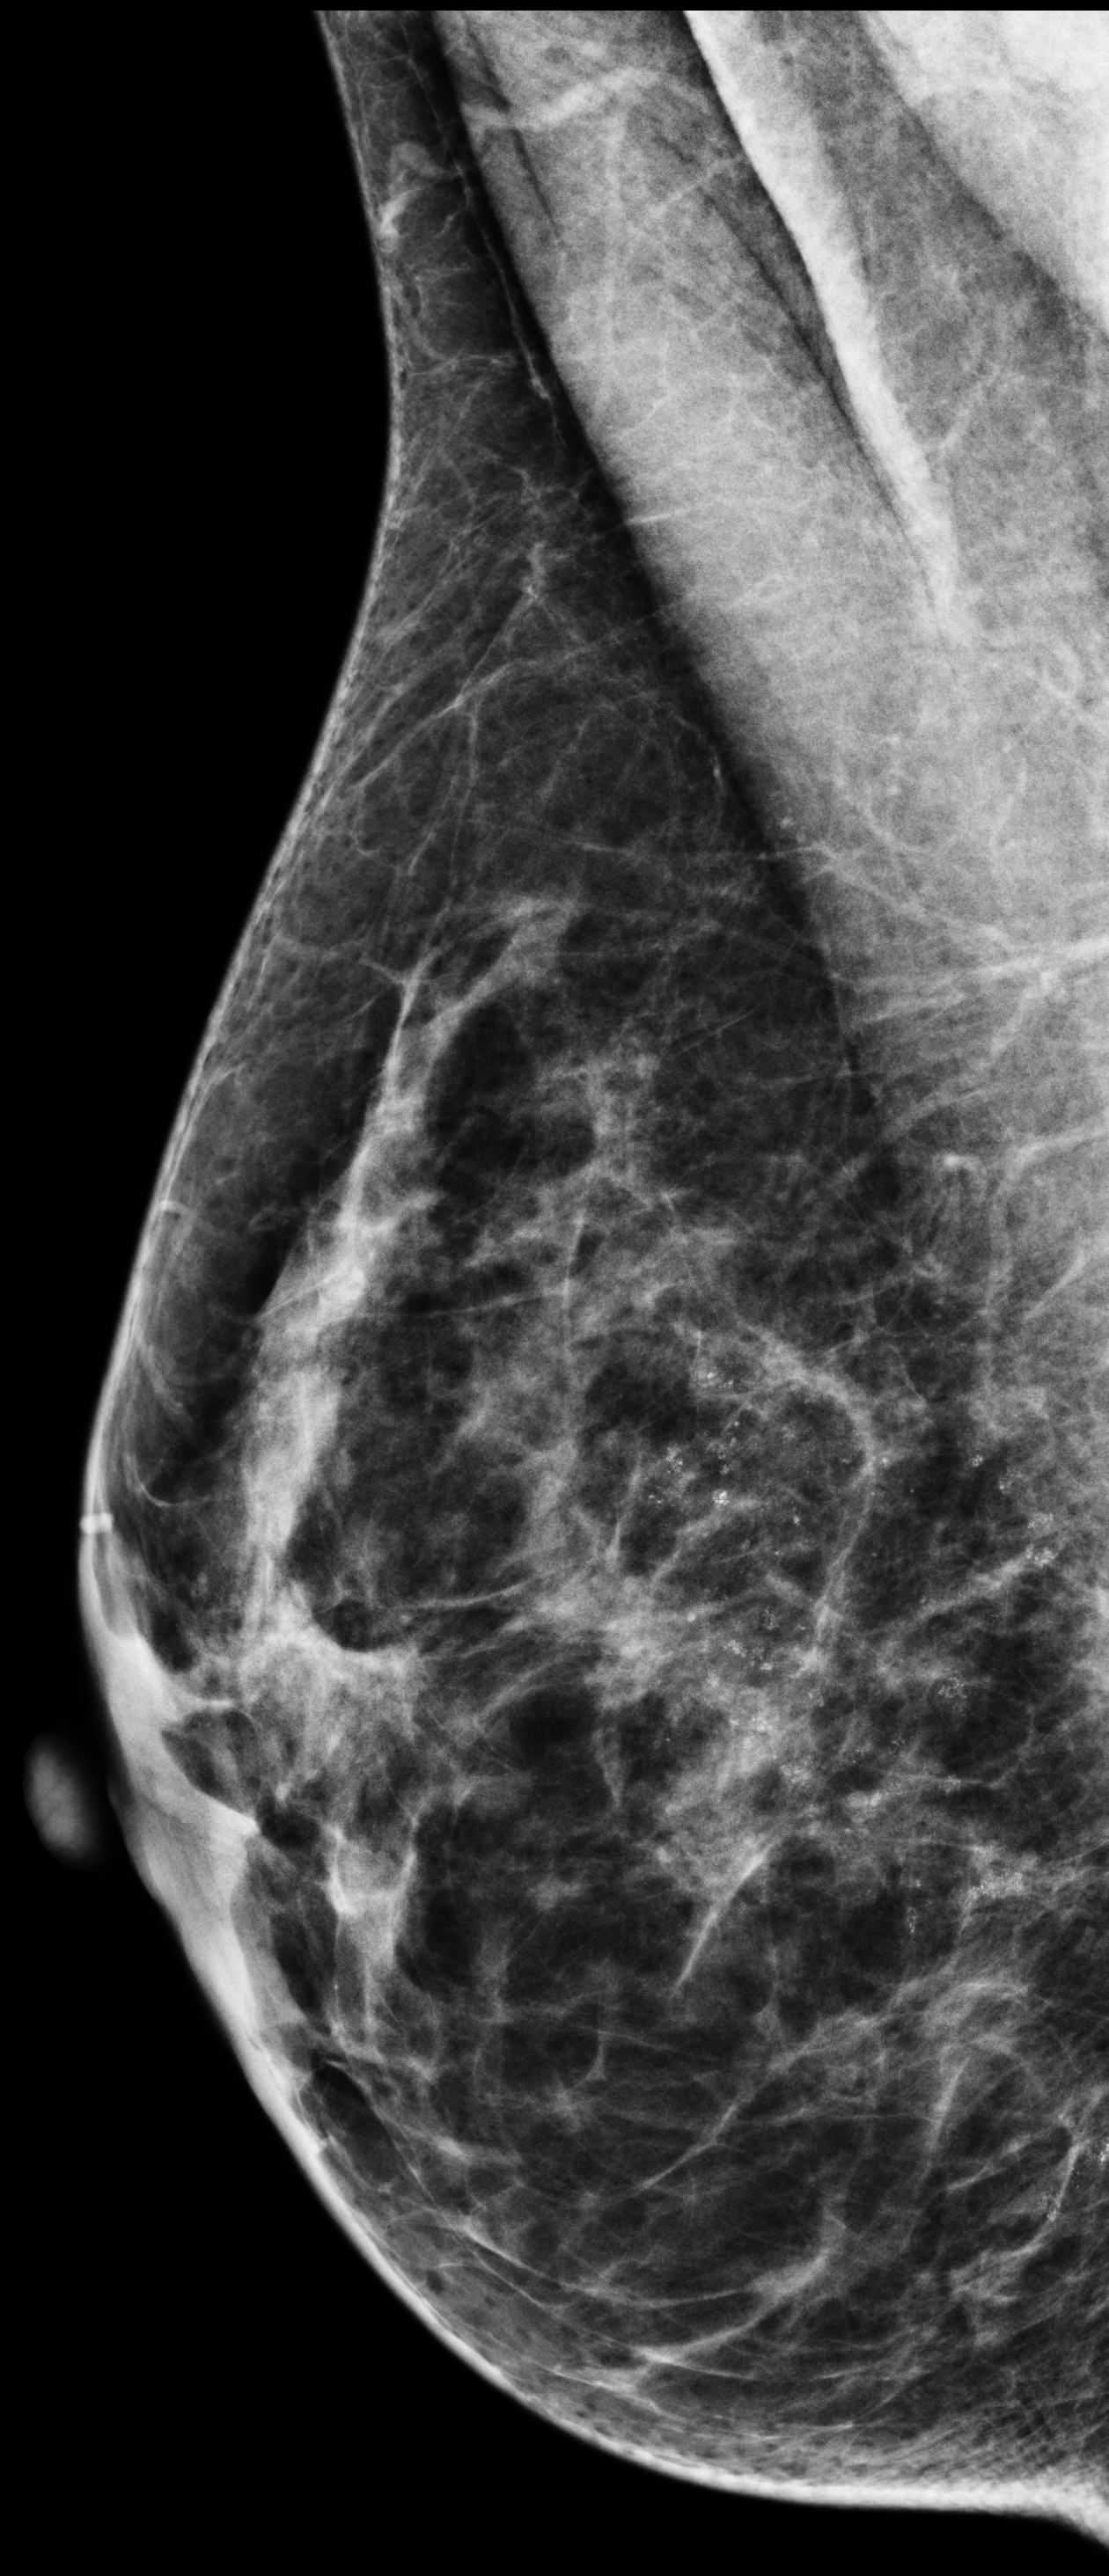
Right mediolateral oblique mammogram.
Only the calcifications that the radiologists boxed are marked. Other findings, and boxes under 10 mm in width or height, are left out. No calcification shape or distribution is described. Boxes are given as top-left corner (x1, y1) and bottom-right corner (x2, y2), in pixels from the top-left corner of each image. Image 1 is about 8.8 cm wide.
Marked in image 1: microcalcifications, at {"x1": 599, "y1": 1286, "x2": 1079, "y2": 1839} and {"x1": 957, "y1": 2032, "x2": 1109, "y2": 2199}.
Size of the boxes: about 38 x 44 mm and 12 x 13 mm (width x height).
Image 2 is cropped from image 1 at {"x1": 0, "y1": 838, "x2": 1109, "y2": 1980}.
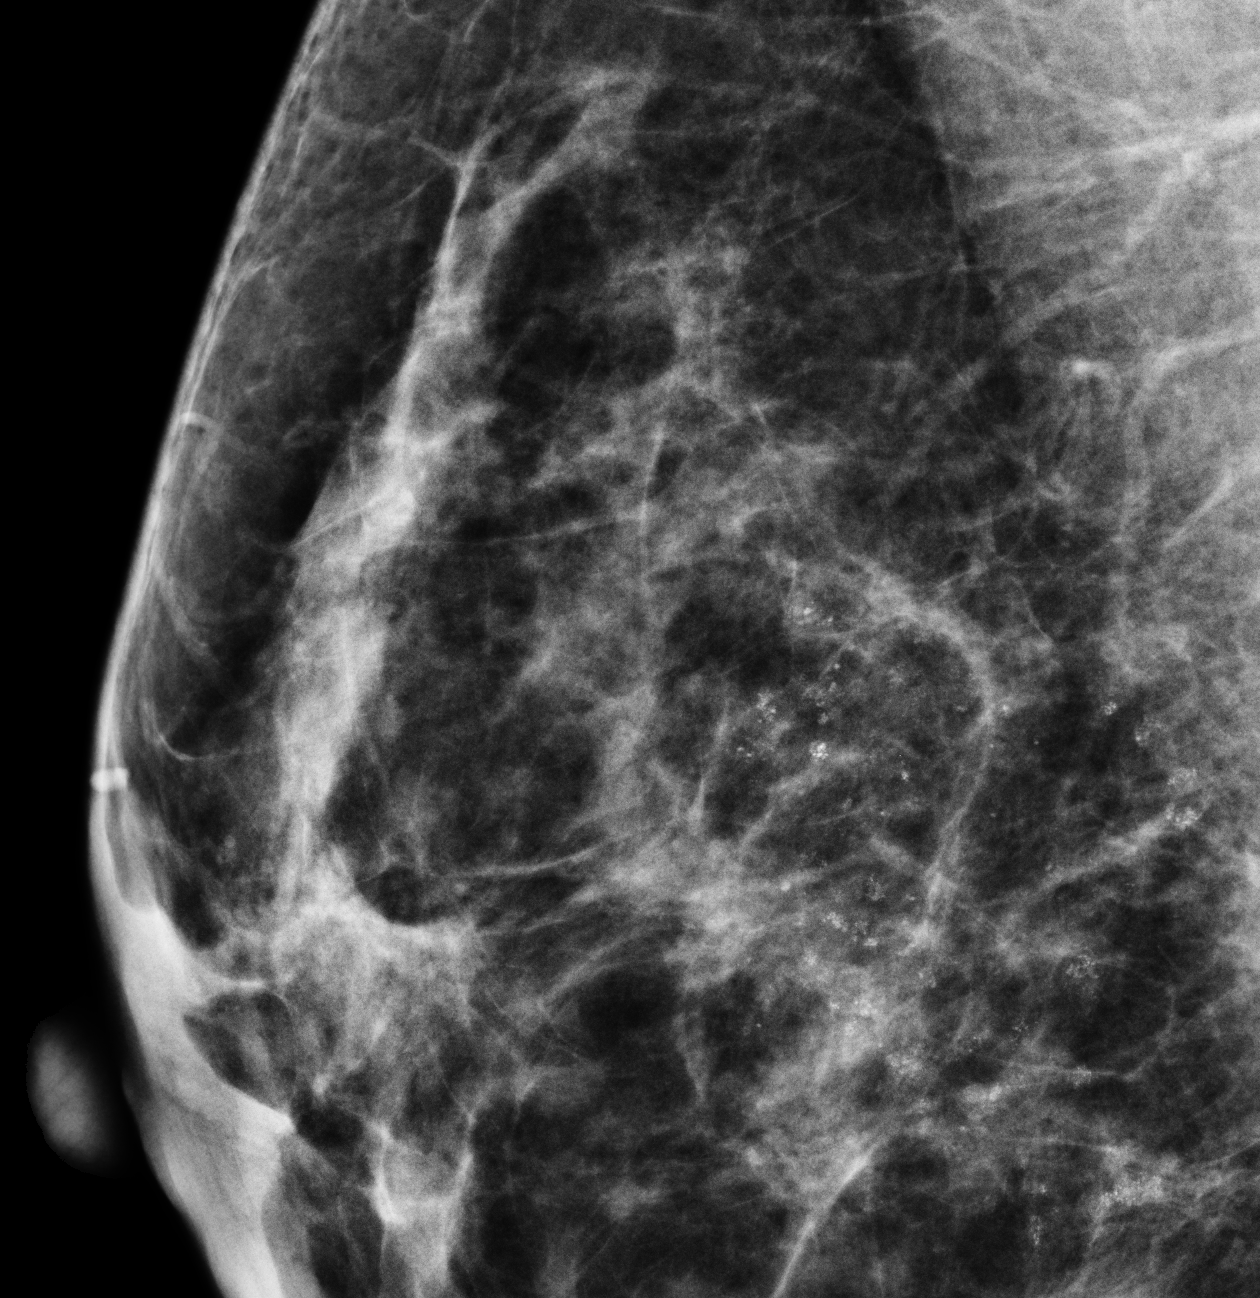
Within this crop (image 2) the box around the marked calcifications lies at {"x1": 680, "y1": 510, "x2": 1226, "y2": 1138}.
Image 2 contains the first of the boxes listed for image 1.
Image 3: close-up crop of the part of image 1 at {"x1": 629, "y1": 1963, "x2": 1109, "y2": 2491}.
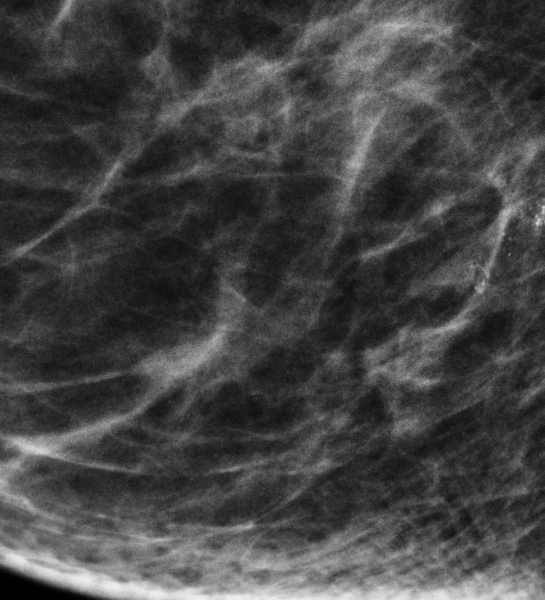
Marked in image 3: microcalcifications, at {"x1": 372, "y1": 79, "x2": 545, "y2": 269}.
Image 3 contains the second of the boxes listed for image 1.